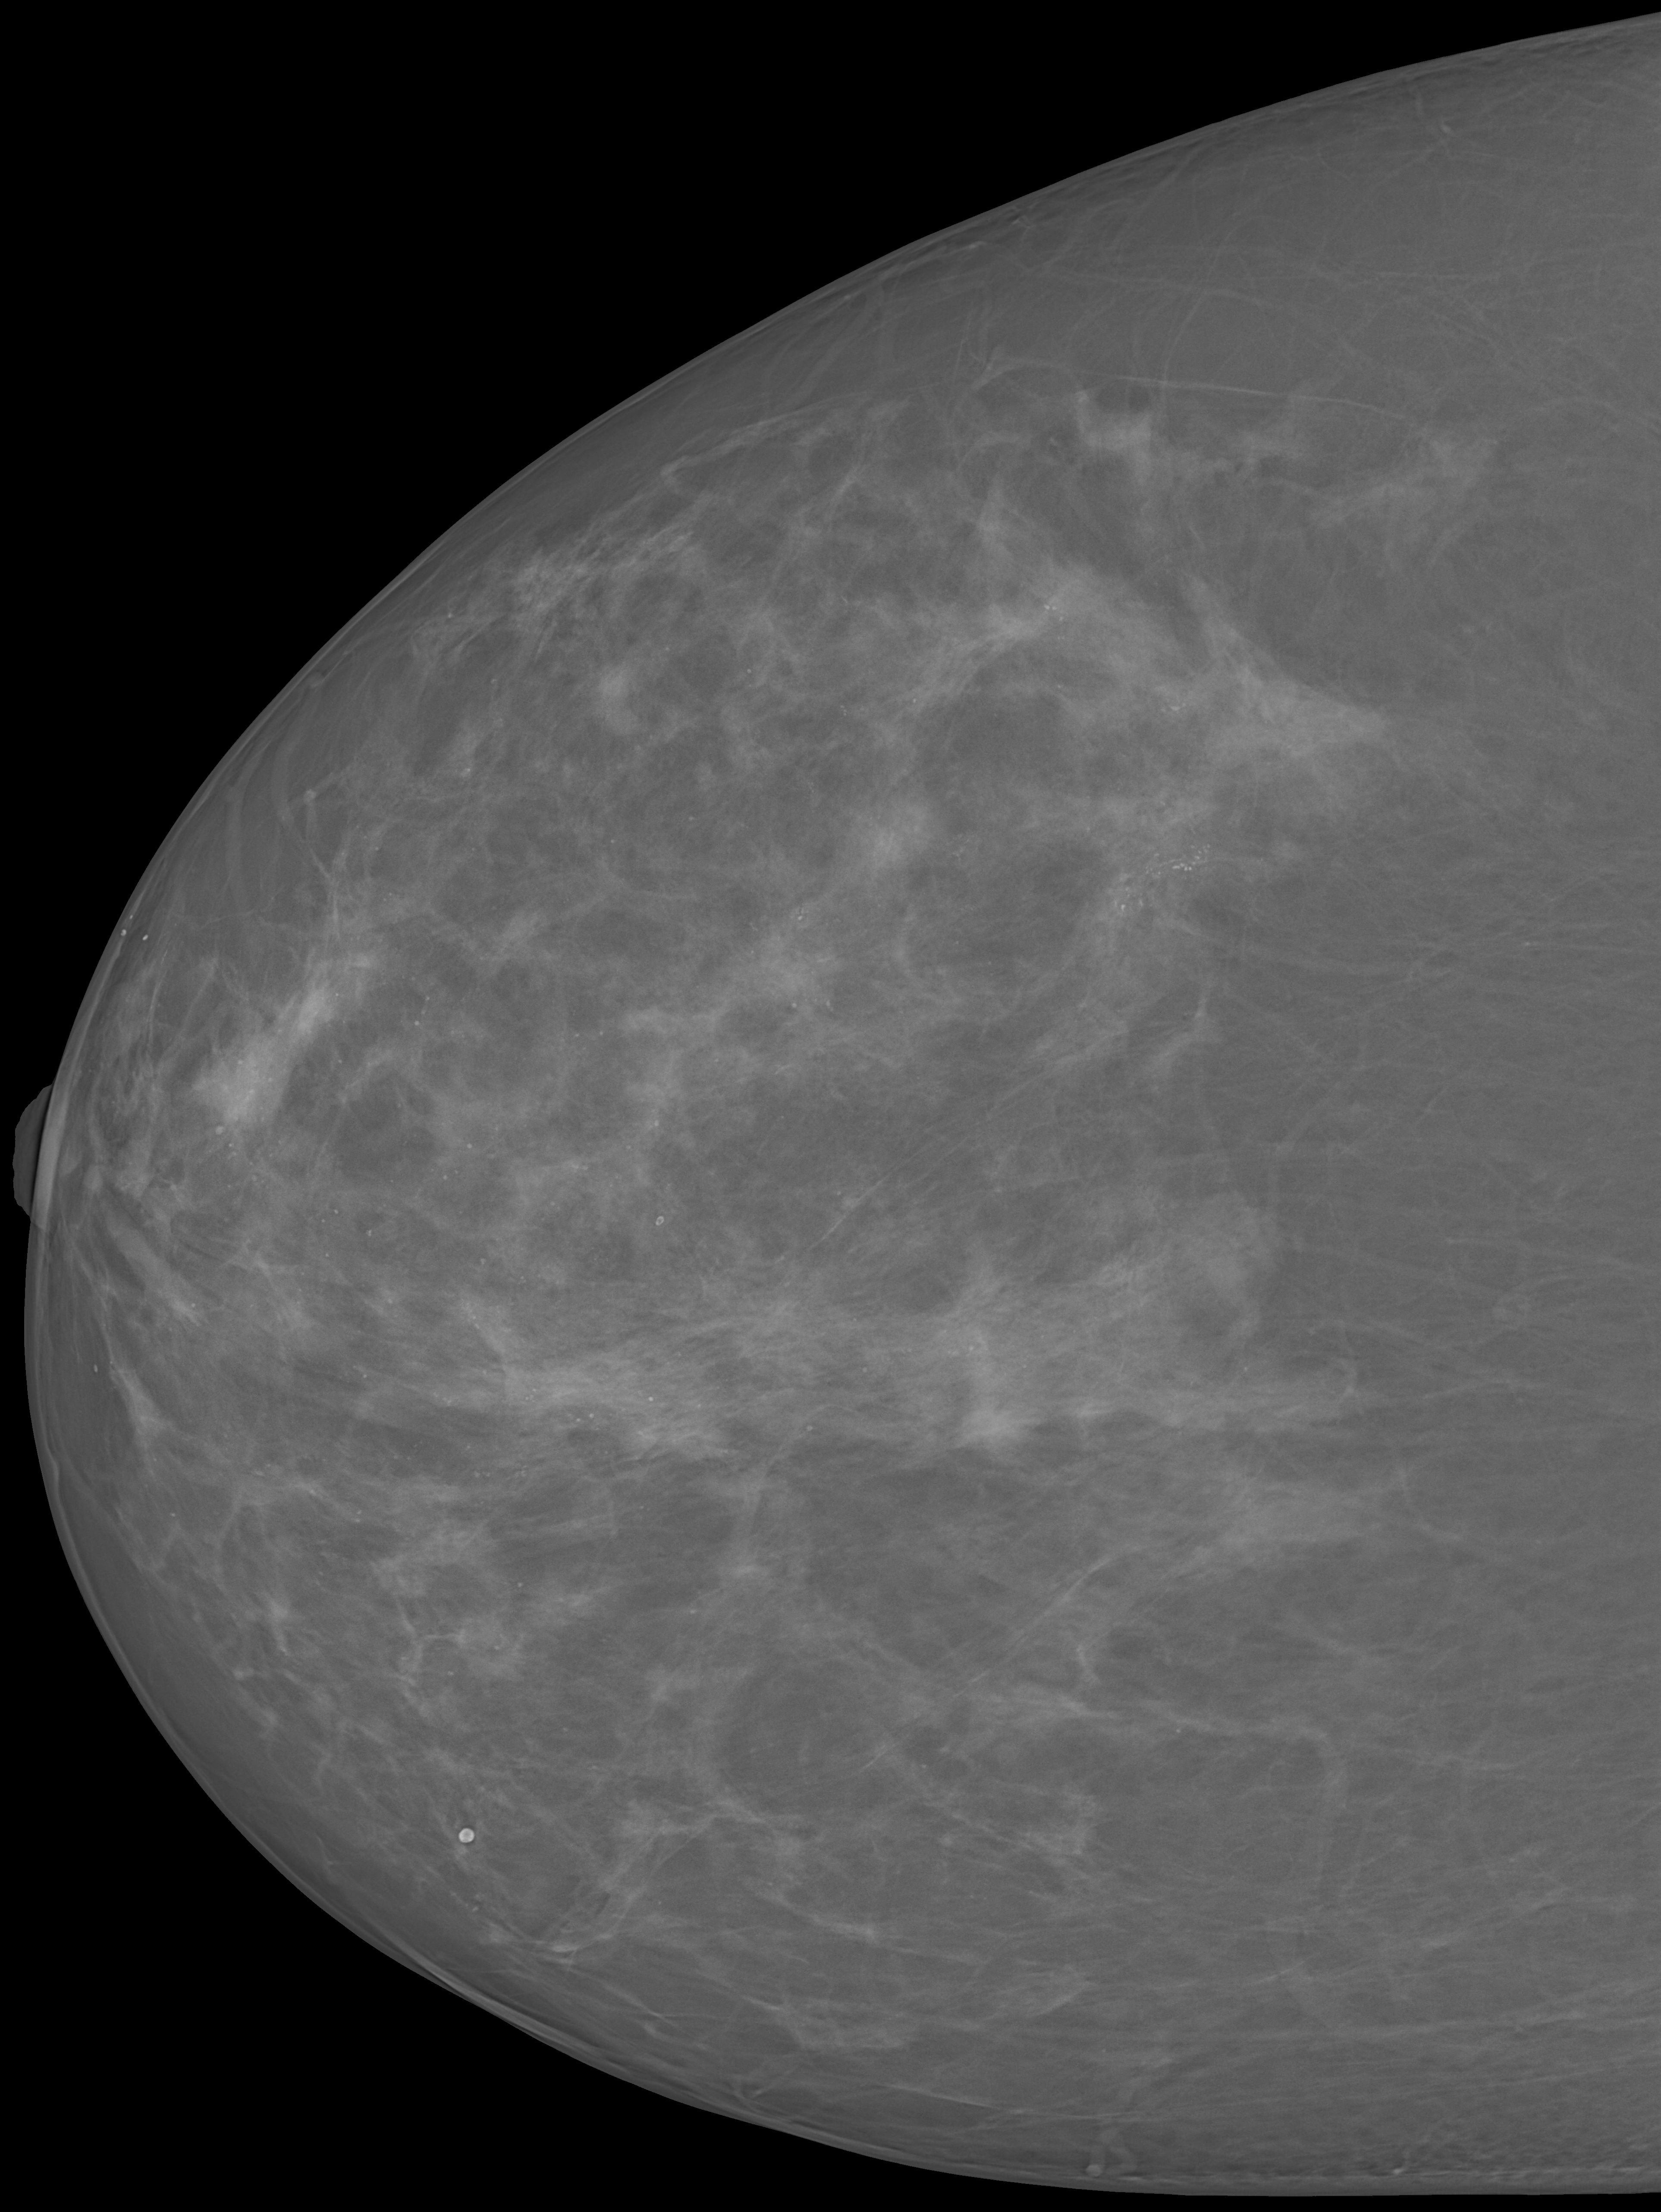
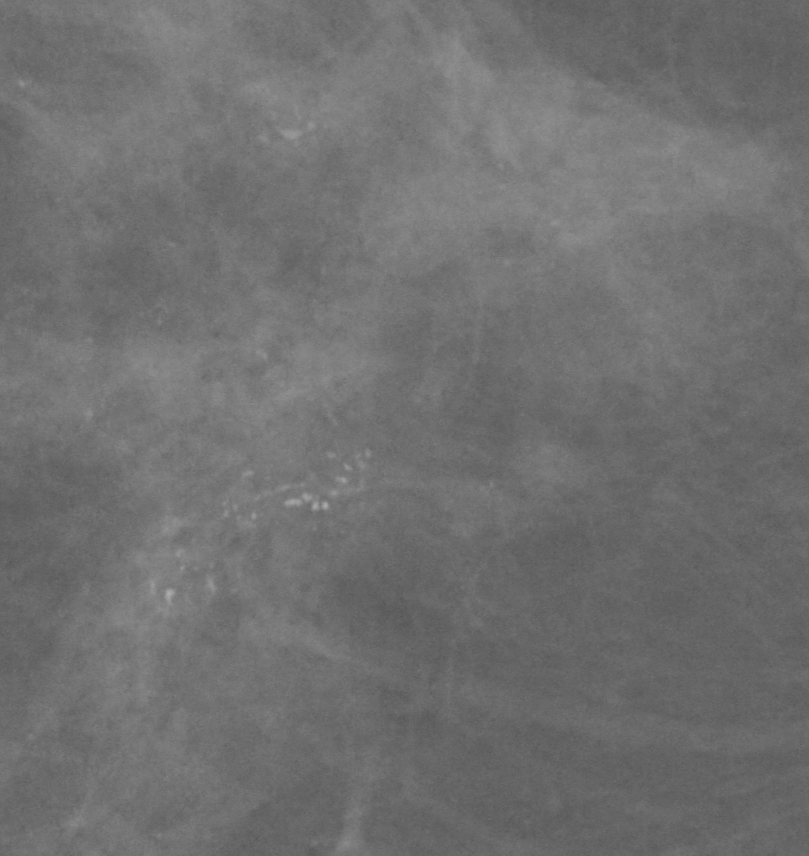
Mammogram of the right breast, craniocaudal view.
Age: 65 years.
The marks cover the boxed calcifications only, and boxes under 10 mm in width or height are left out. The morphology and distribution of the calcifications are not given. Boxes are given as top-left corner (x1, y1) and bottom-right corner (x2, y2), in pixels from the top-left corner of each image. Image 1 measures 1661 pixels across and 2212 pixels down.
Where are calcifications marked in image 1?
The radiologists marked calcifications in image 1: (x1=1086, y1=847, x2=1216, y2=936).
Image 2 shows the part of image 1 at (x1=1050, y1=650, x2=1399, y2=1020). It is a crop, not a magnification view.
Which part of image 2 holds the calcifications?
Calcifications are marked in image 2 (one box): (x1=85, y1=455, x2=385, y2=663).